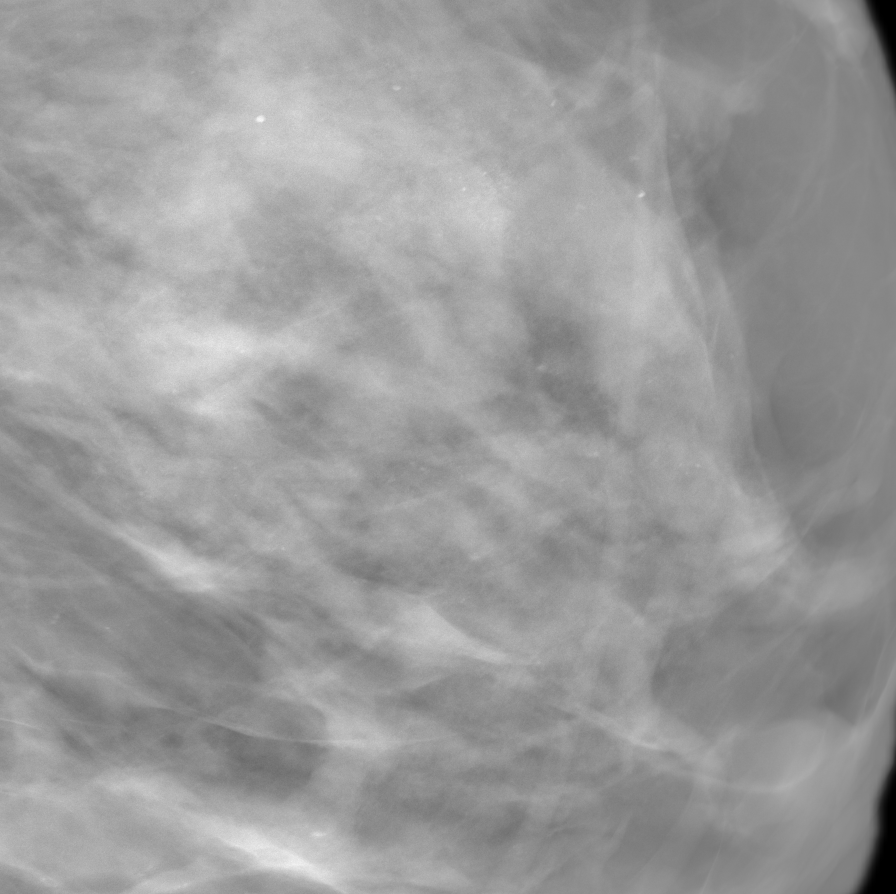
This image is cropped from a mammogram.
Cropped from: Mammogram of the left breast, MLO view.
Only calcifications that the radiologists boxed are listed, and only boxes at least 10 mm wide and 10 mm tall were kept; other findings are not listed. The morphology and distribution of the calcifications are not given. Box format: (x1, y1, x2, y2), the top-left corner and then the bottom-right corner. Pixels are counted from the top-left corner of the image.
In the image, one box marks microcalcifications, at (347, 63, 662, 265).